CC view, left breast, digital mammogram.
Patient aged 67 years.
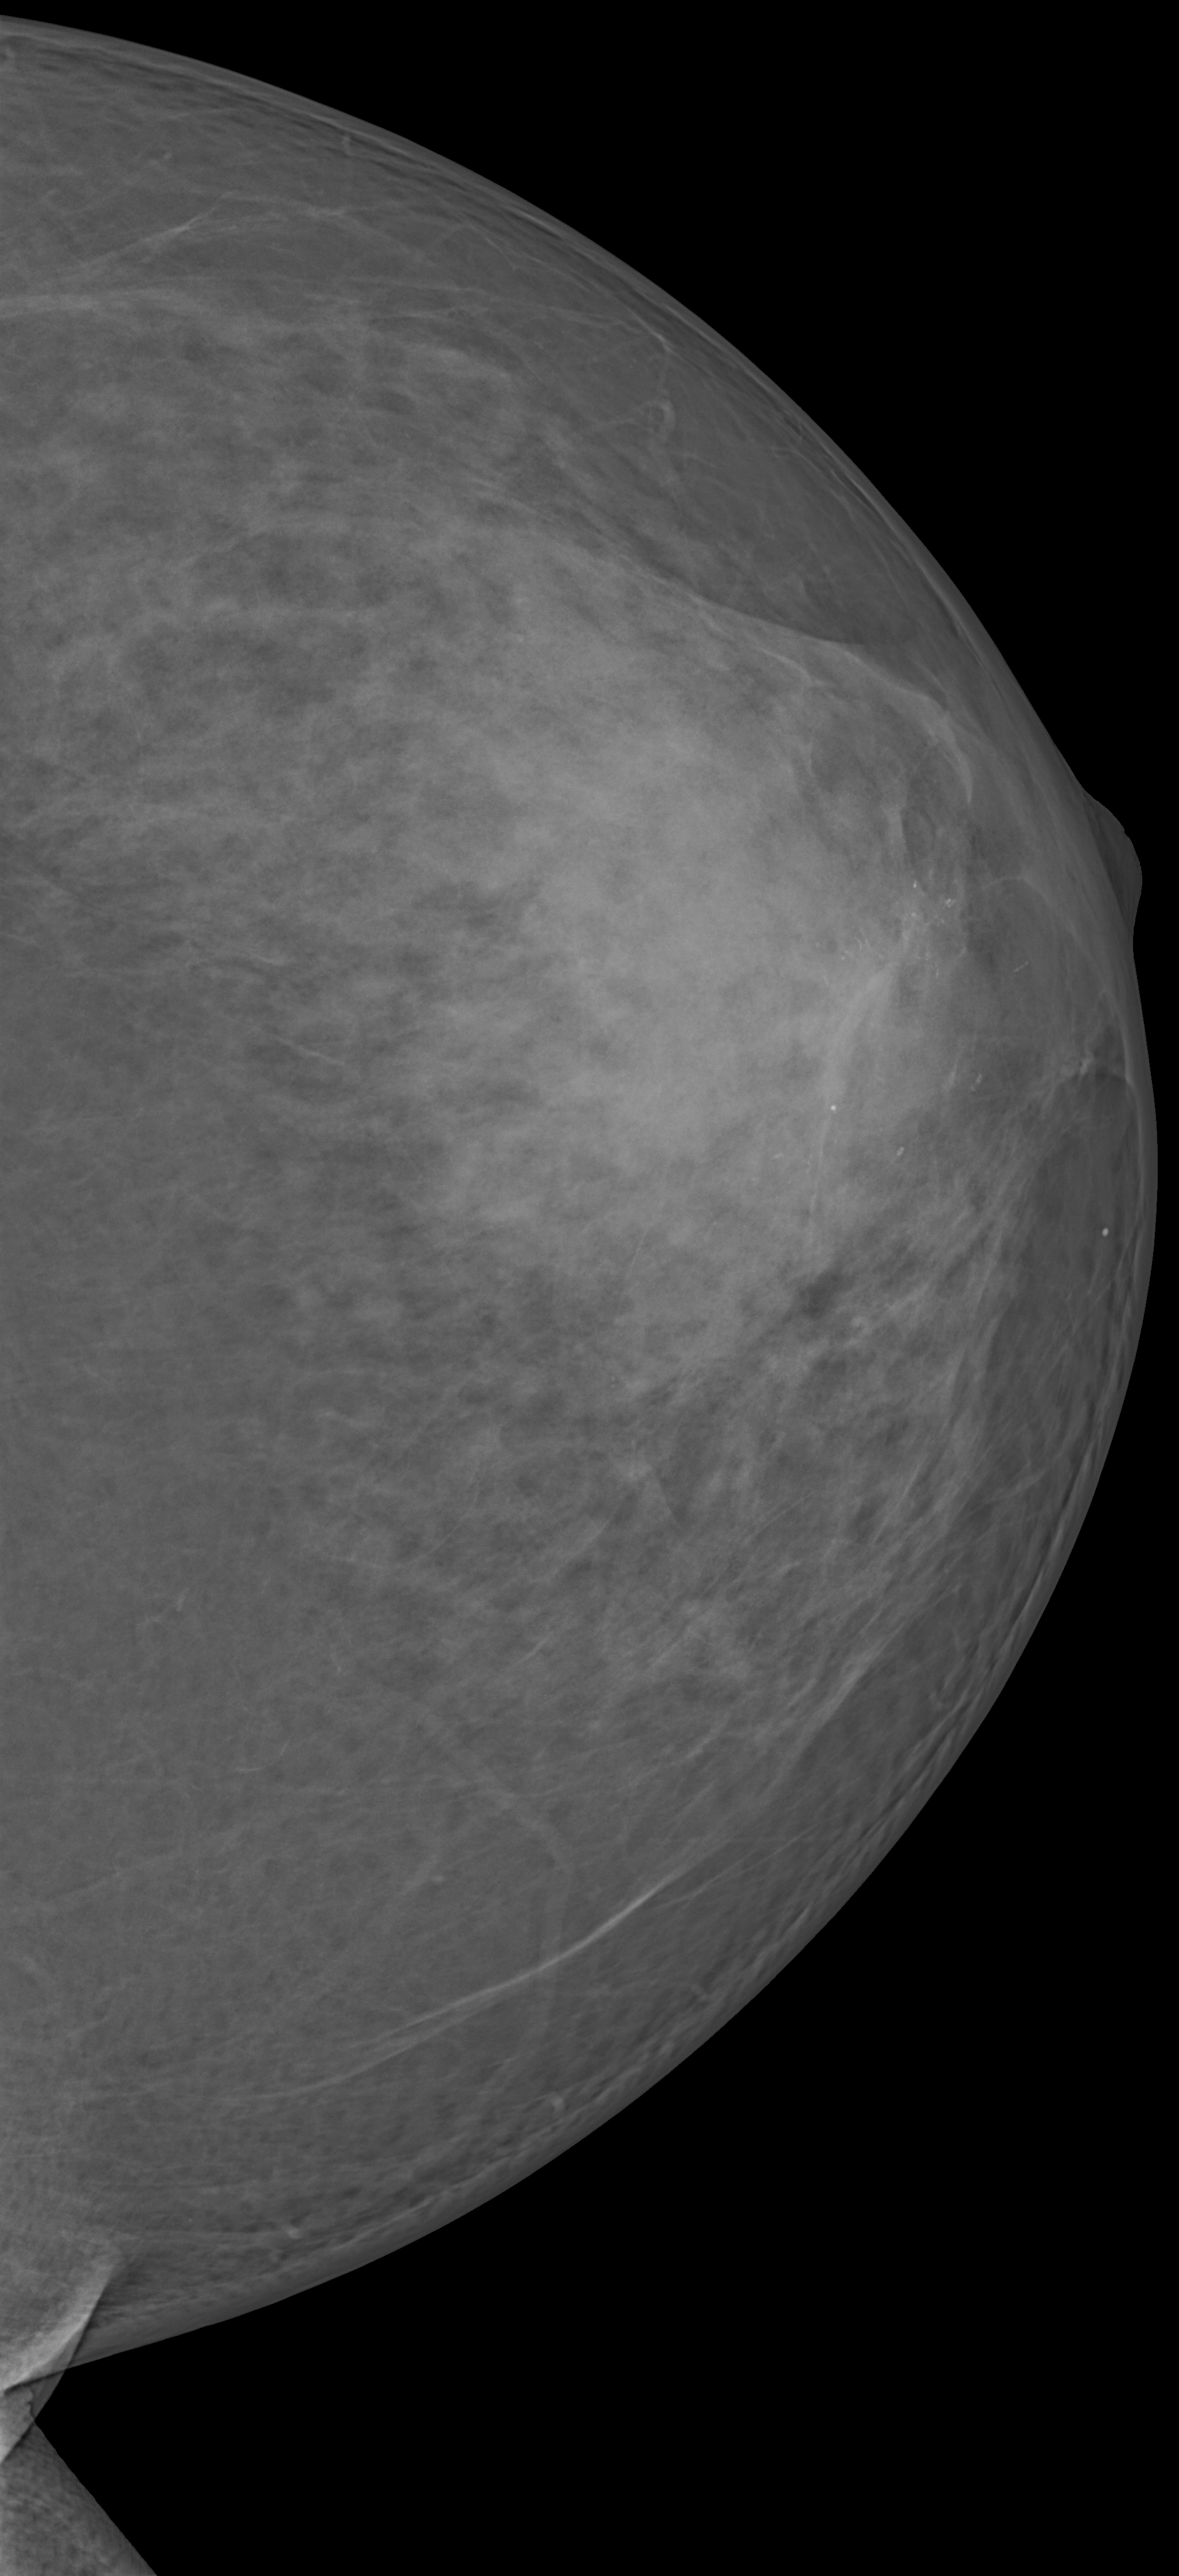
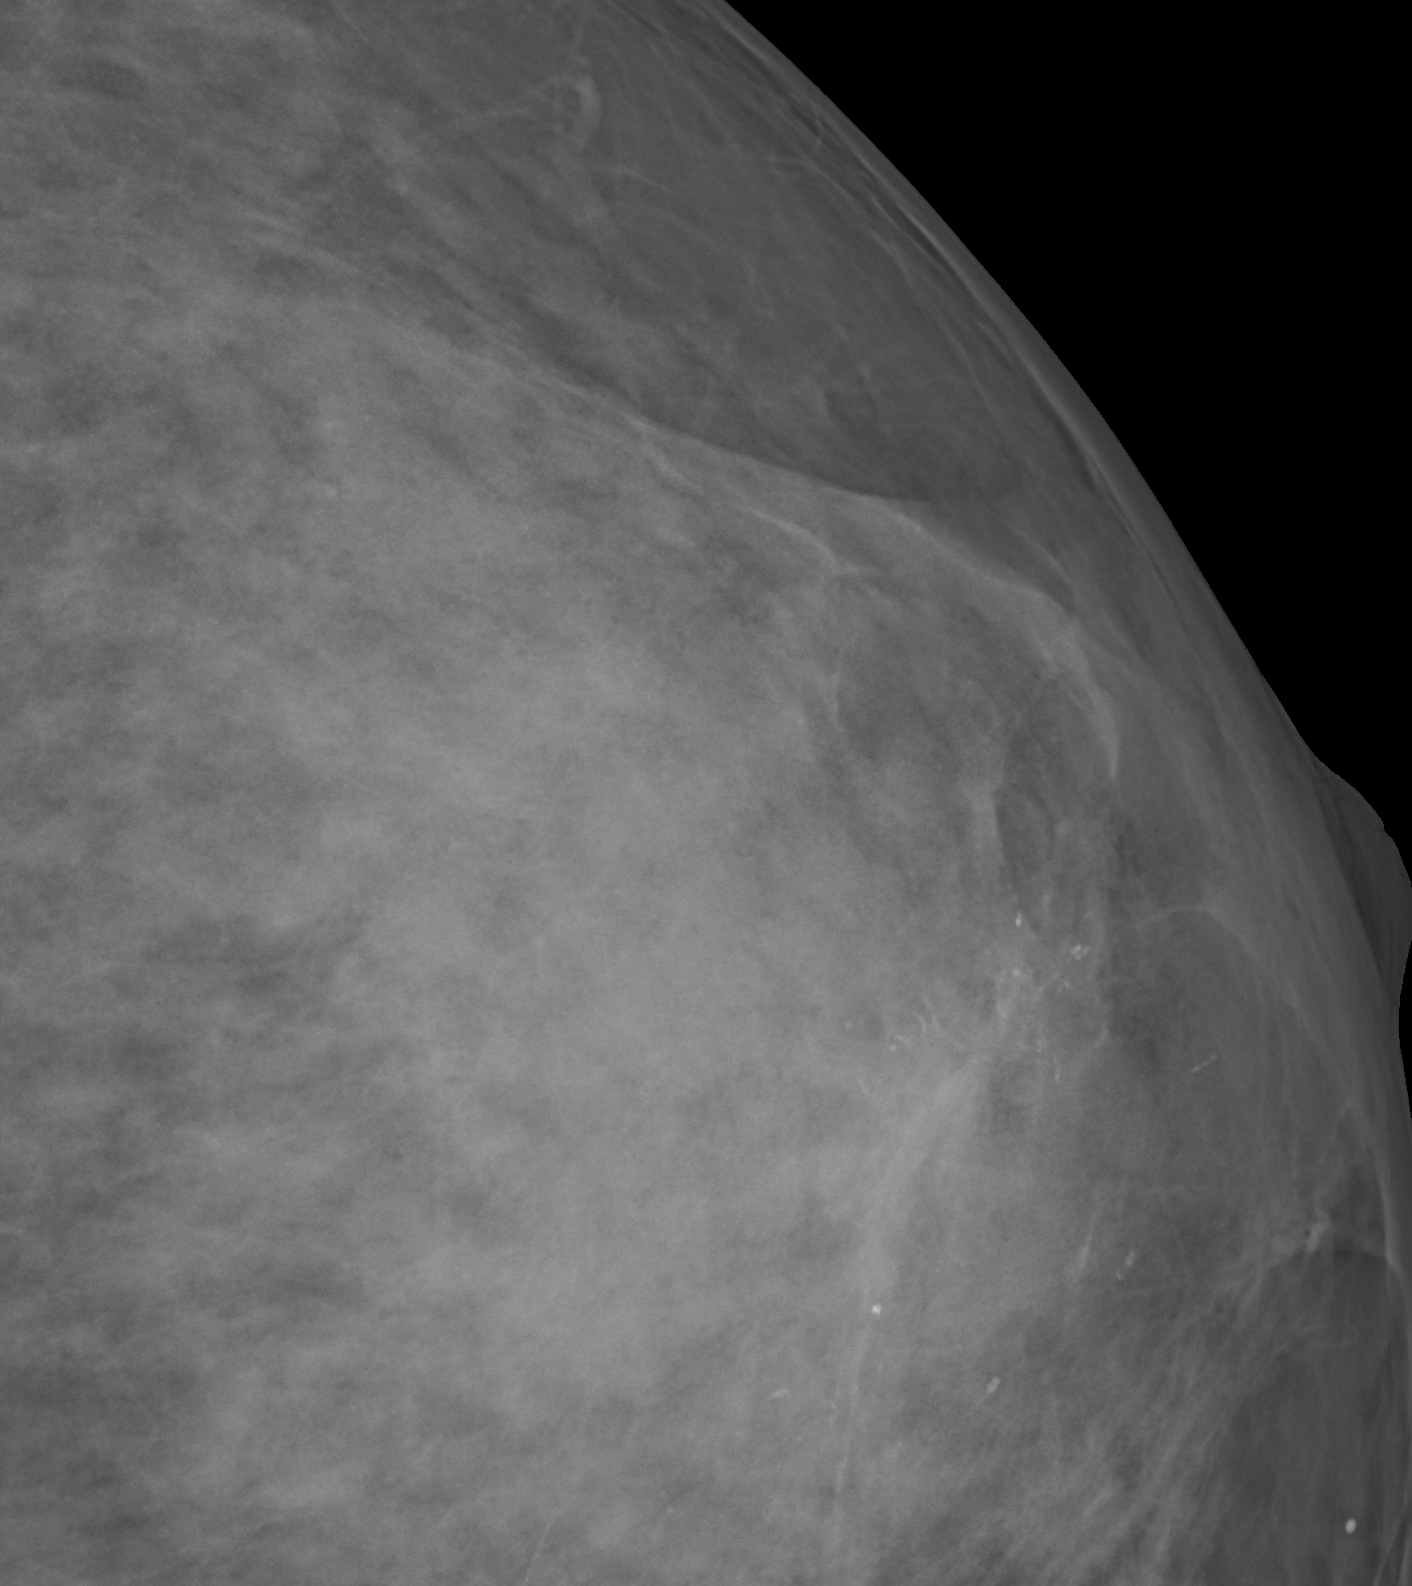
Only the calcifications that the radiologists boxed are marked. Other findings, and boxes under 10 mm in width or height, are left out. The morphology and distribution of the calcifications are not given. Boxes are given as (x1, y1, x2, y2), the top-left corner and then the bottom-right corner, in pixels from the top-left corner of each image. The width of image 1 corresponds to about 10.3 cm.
In image 1, one box marks calcifications, at (782, 847, 1042, 1205).
The box measures about 23 x 31 mm (width x height).
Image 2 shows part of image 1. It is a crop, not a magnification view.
Marked in image 2: calcifications, at (786, 854, 1240, 1478).